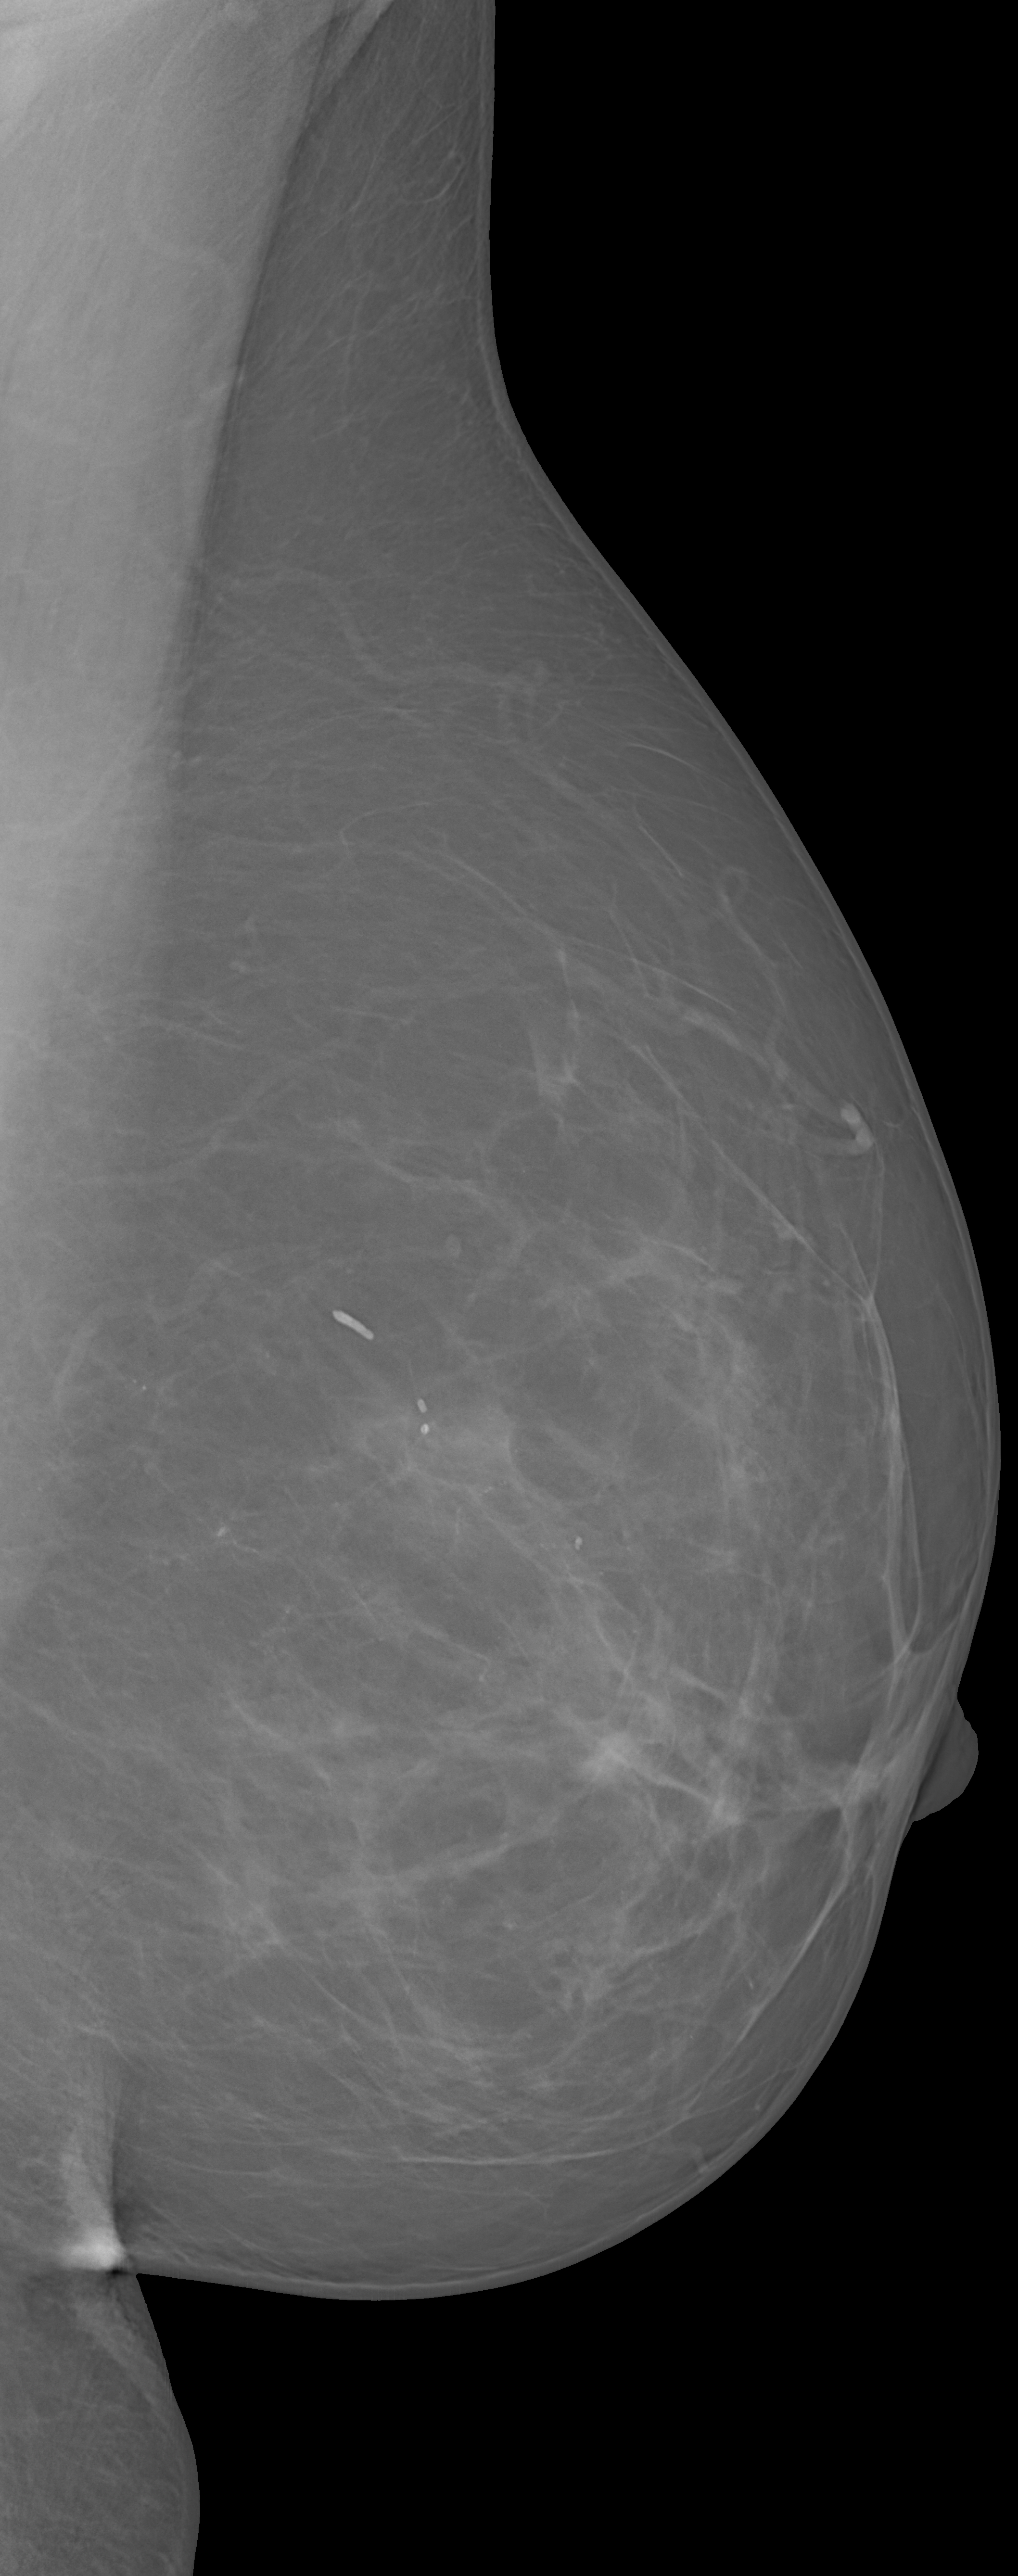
This is the MLO view of the left breast.
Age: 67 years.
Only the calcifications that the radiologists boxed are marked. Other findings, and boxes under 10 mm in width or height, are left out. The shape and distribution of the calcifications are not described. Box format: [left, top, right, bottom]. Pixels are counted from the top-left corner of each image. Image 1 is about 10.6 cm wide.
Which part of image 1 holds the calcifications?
The radiologists marked calcifications in image 1: [63, 1434, 678, 1723].
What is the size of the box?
Size of the box: about 64 x 30 mm (width x height).
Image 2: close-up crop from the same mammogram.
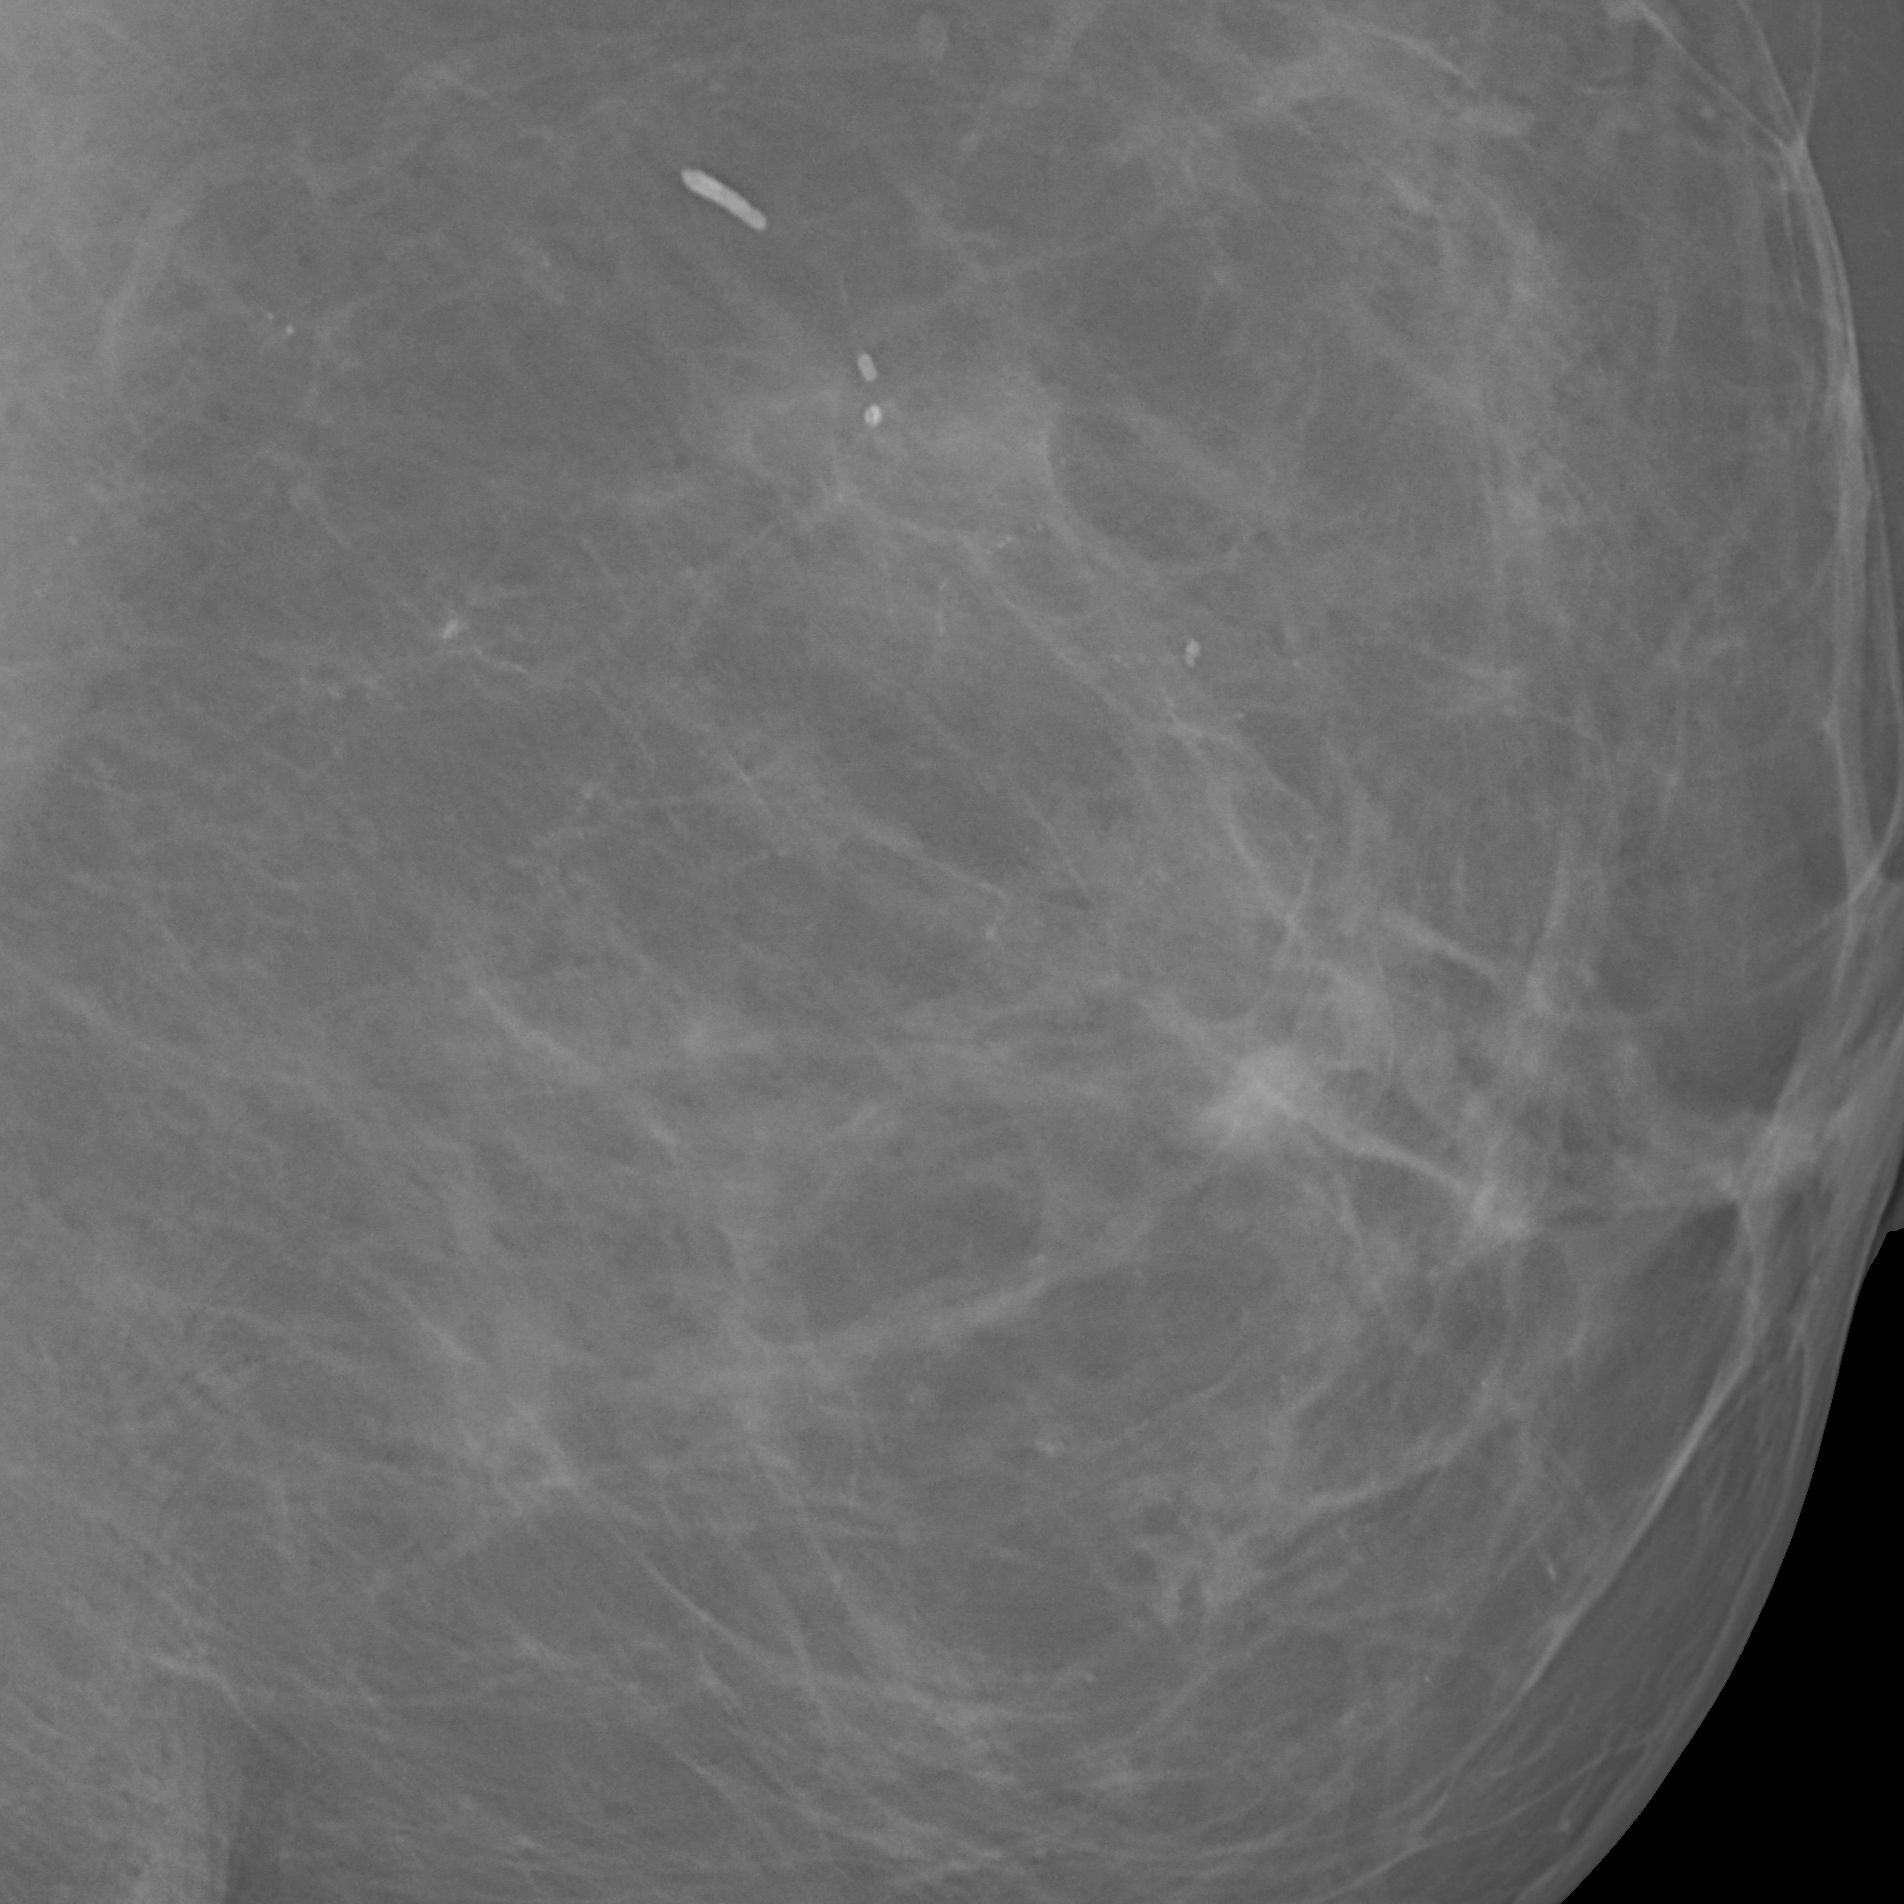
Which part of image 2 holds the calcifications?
Marked in image 2: calcifications, at [121, 427, 1399, 1026].